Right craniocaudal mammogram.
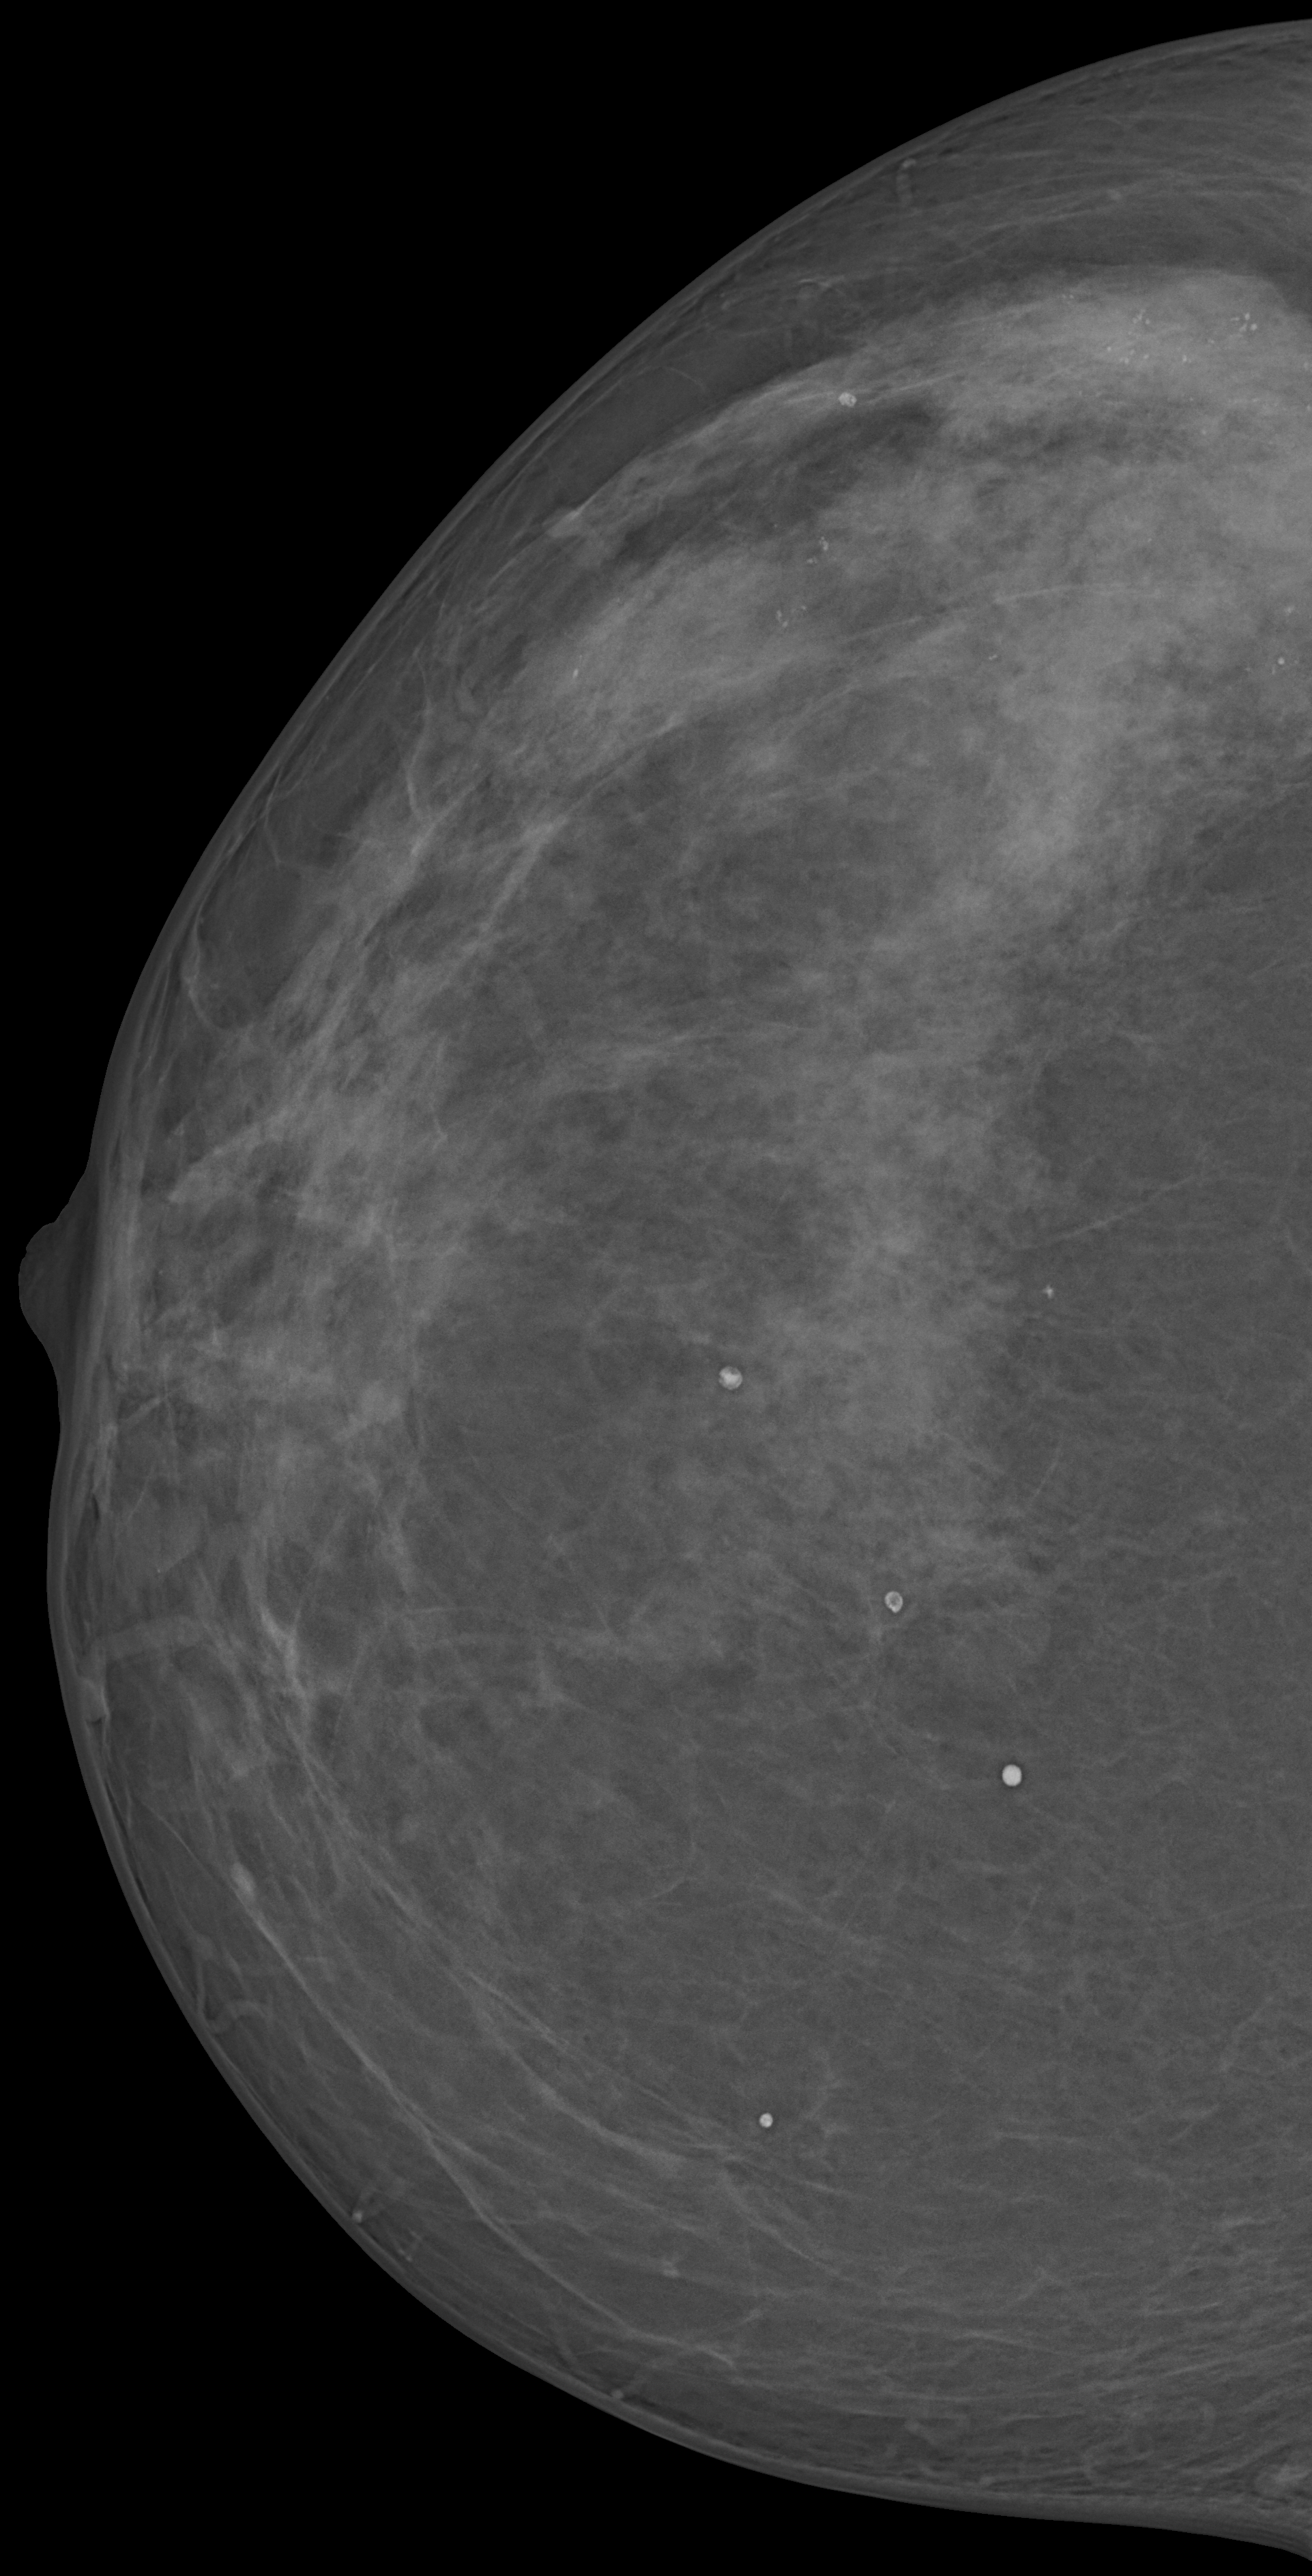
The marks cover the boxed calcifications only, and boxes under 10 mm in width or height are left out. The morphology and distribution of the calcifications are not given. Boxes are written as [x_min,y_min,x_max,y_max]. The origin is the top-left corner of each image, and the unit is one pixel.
{"image": 1, "finding": "calcifications", "boxes": [[510,278,1312,767]]}
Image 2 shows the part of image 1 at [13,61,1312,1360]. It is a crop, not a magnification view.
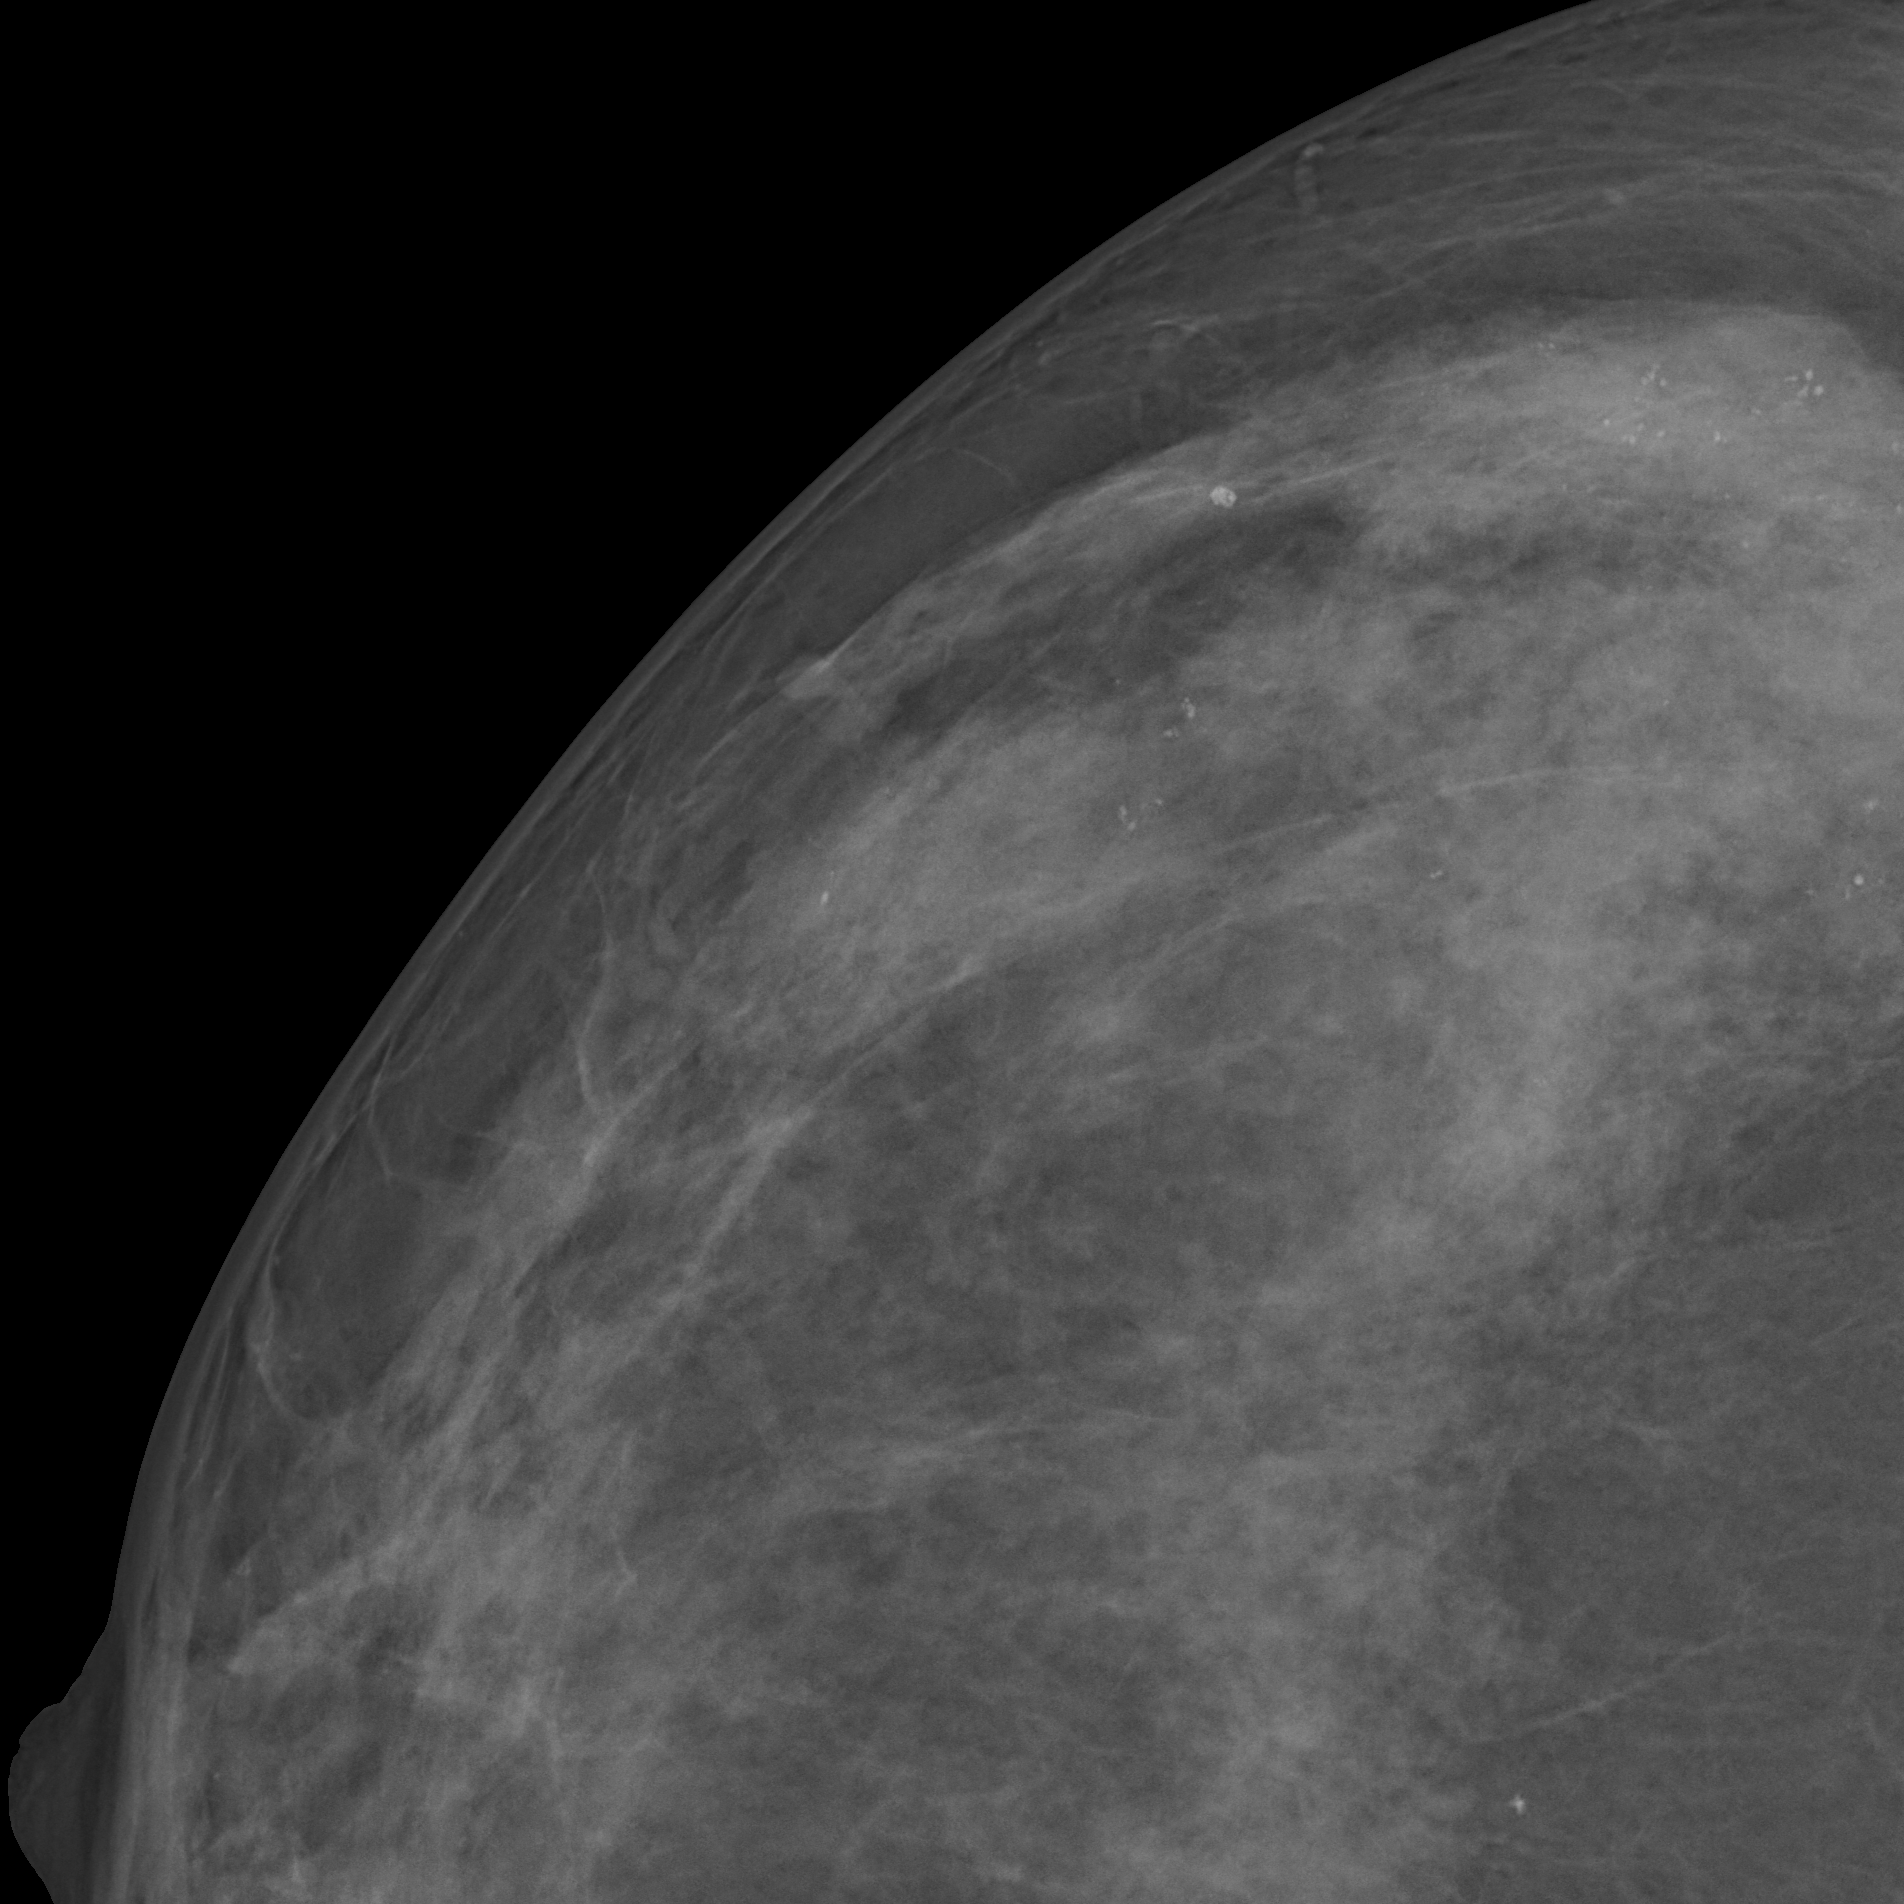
{"image": 2, "finding": "calcifications", "boxes": [[728,318,1904,1036]]}